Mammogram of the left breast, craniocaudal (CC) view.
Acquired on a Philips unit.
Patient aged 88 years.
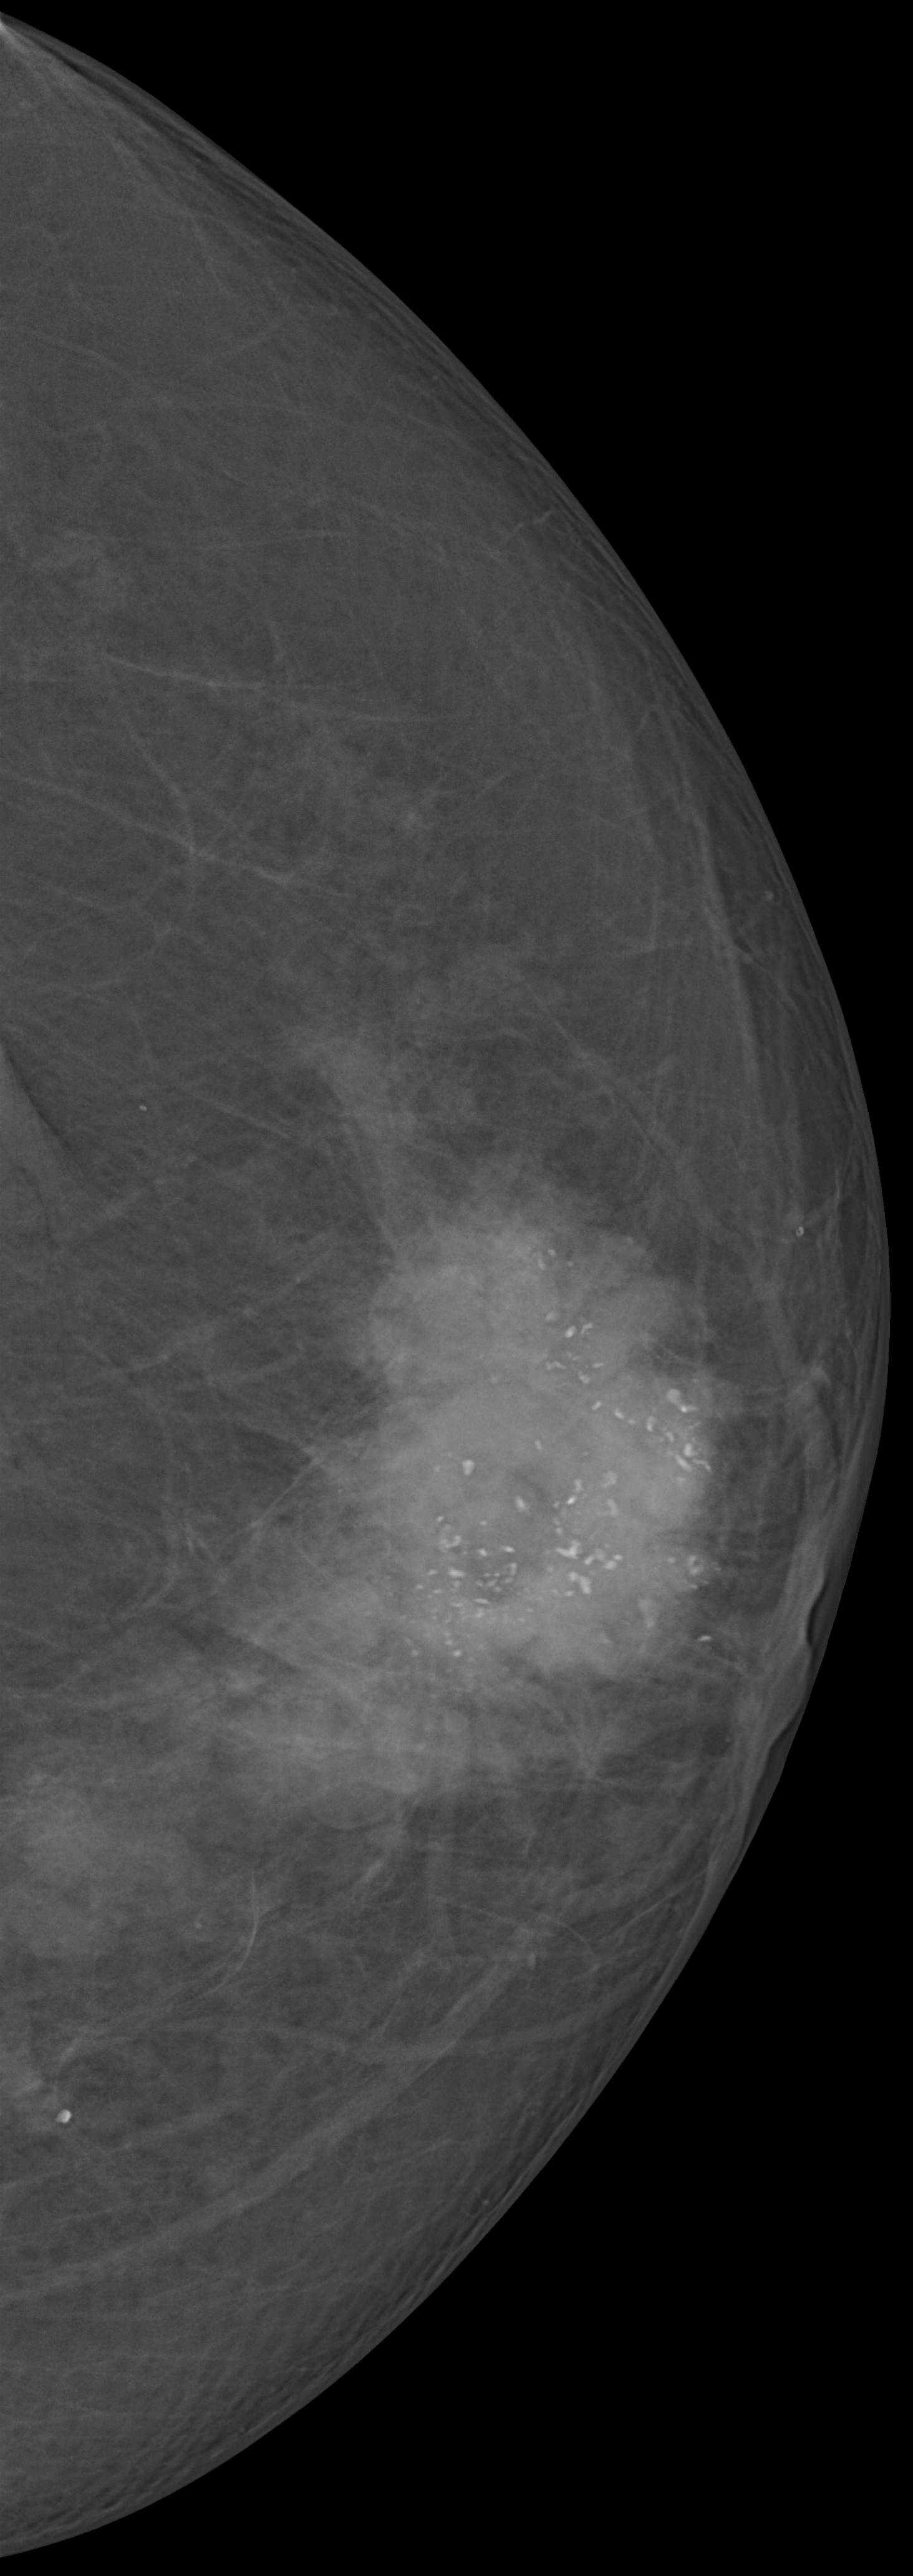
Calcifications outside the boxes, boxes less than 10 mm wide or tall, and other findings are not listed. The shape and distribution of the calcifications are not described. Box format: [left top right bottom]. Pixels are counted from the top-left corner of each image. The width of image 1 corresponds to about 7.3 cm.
Marked microcalcifications in image 1: [386 1218 740 1667]
Box size (width x height): about 28 x 36 mm
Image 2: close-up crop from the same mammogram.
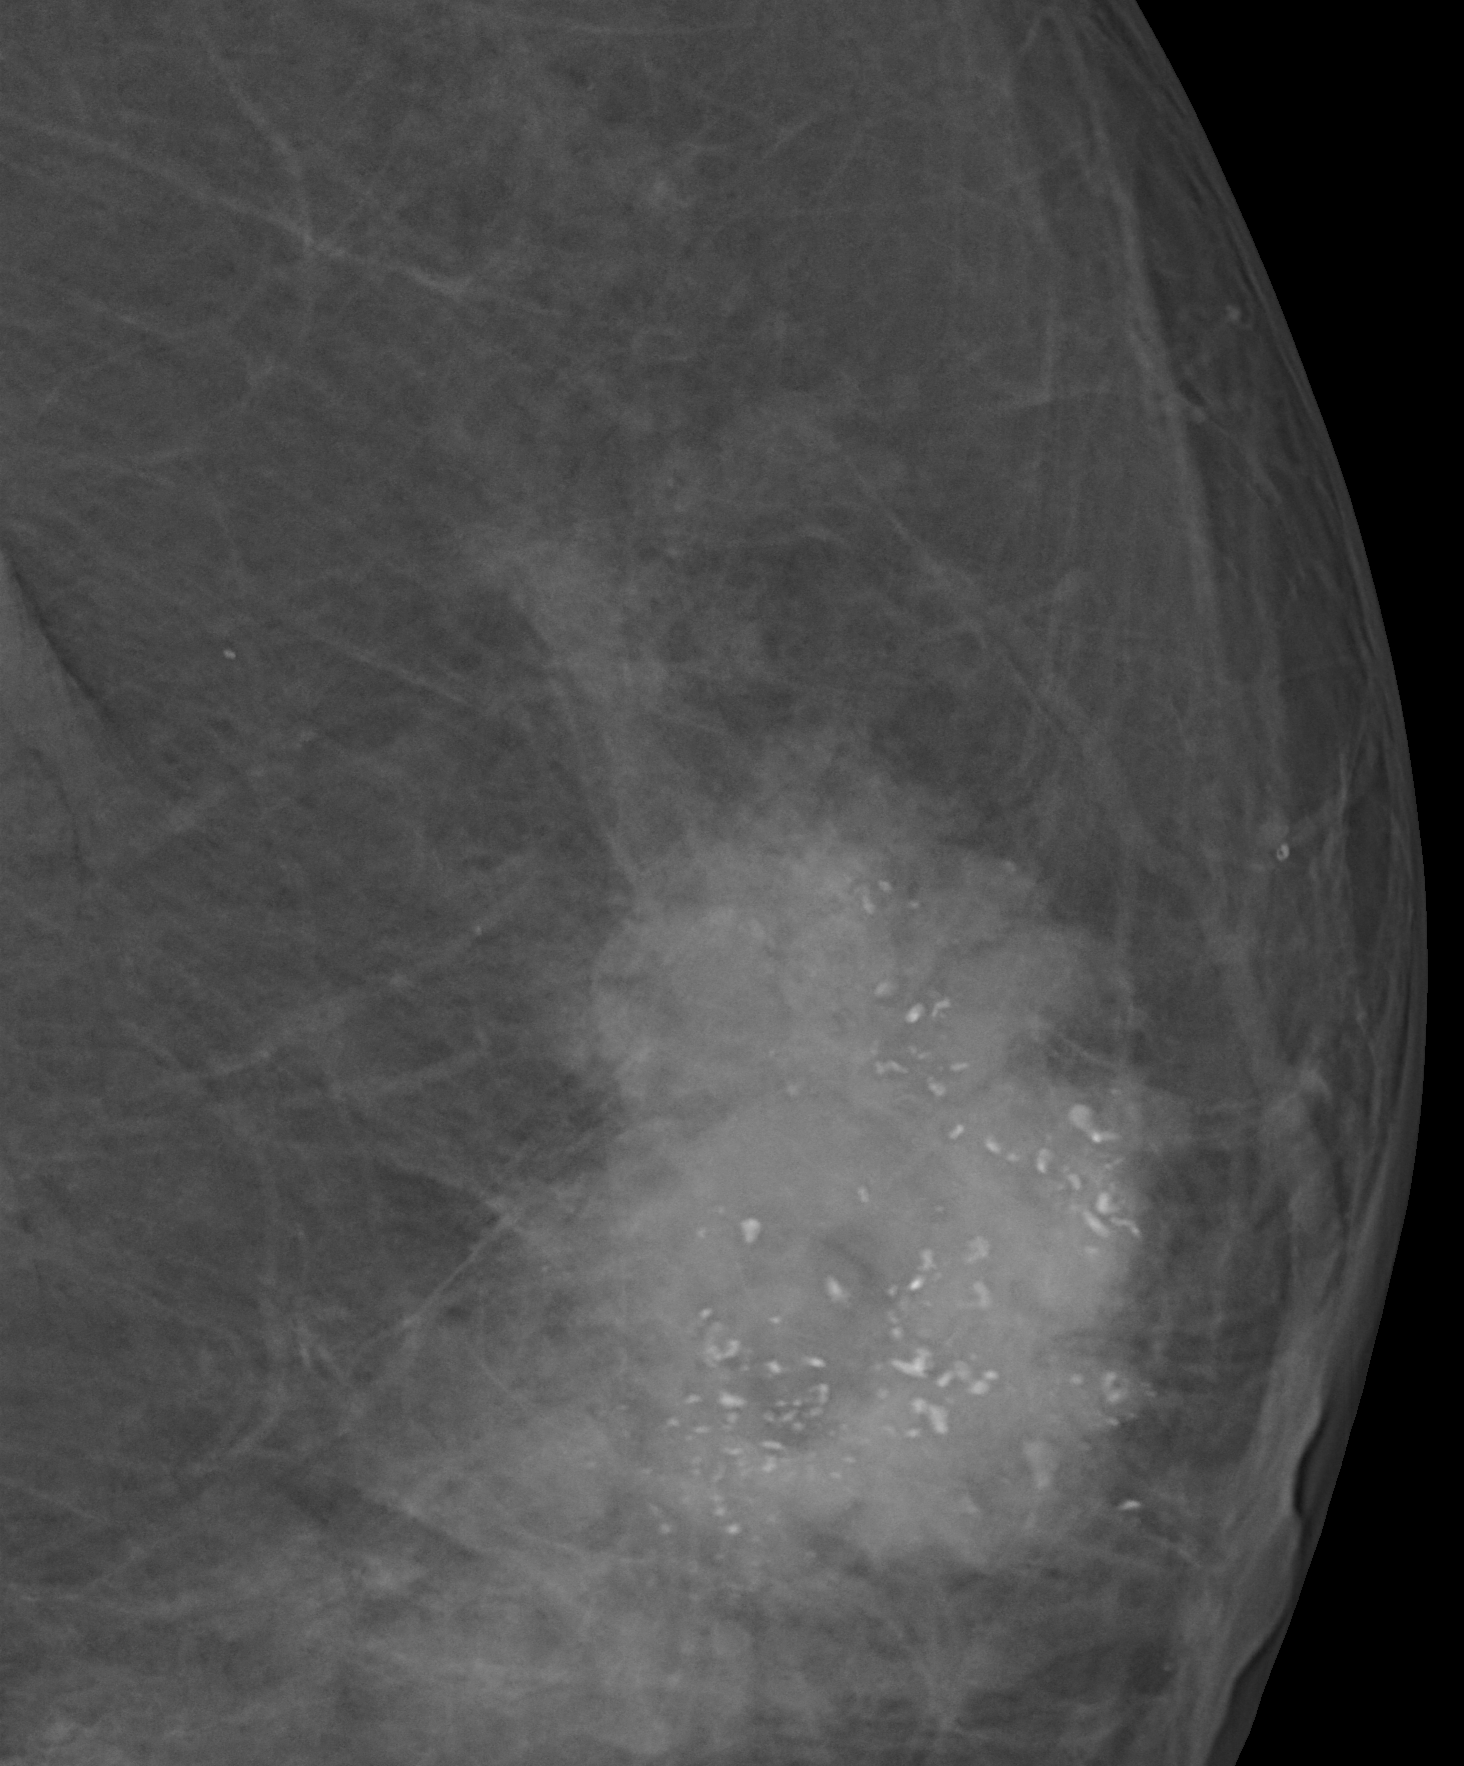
Marked microcalcifications in image 2: [619 831 1186 1551]